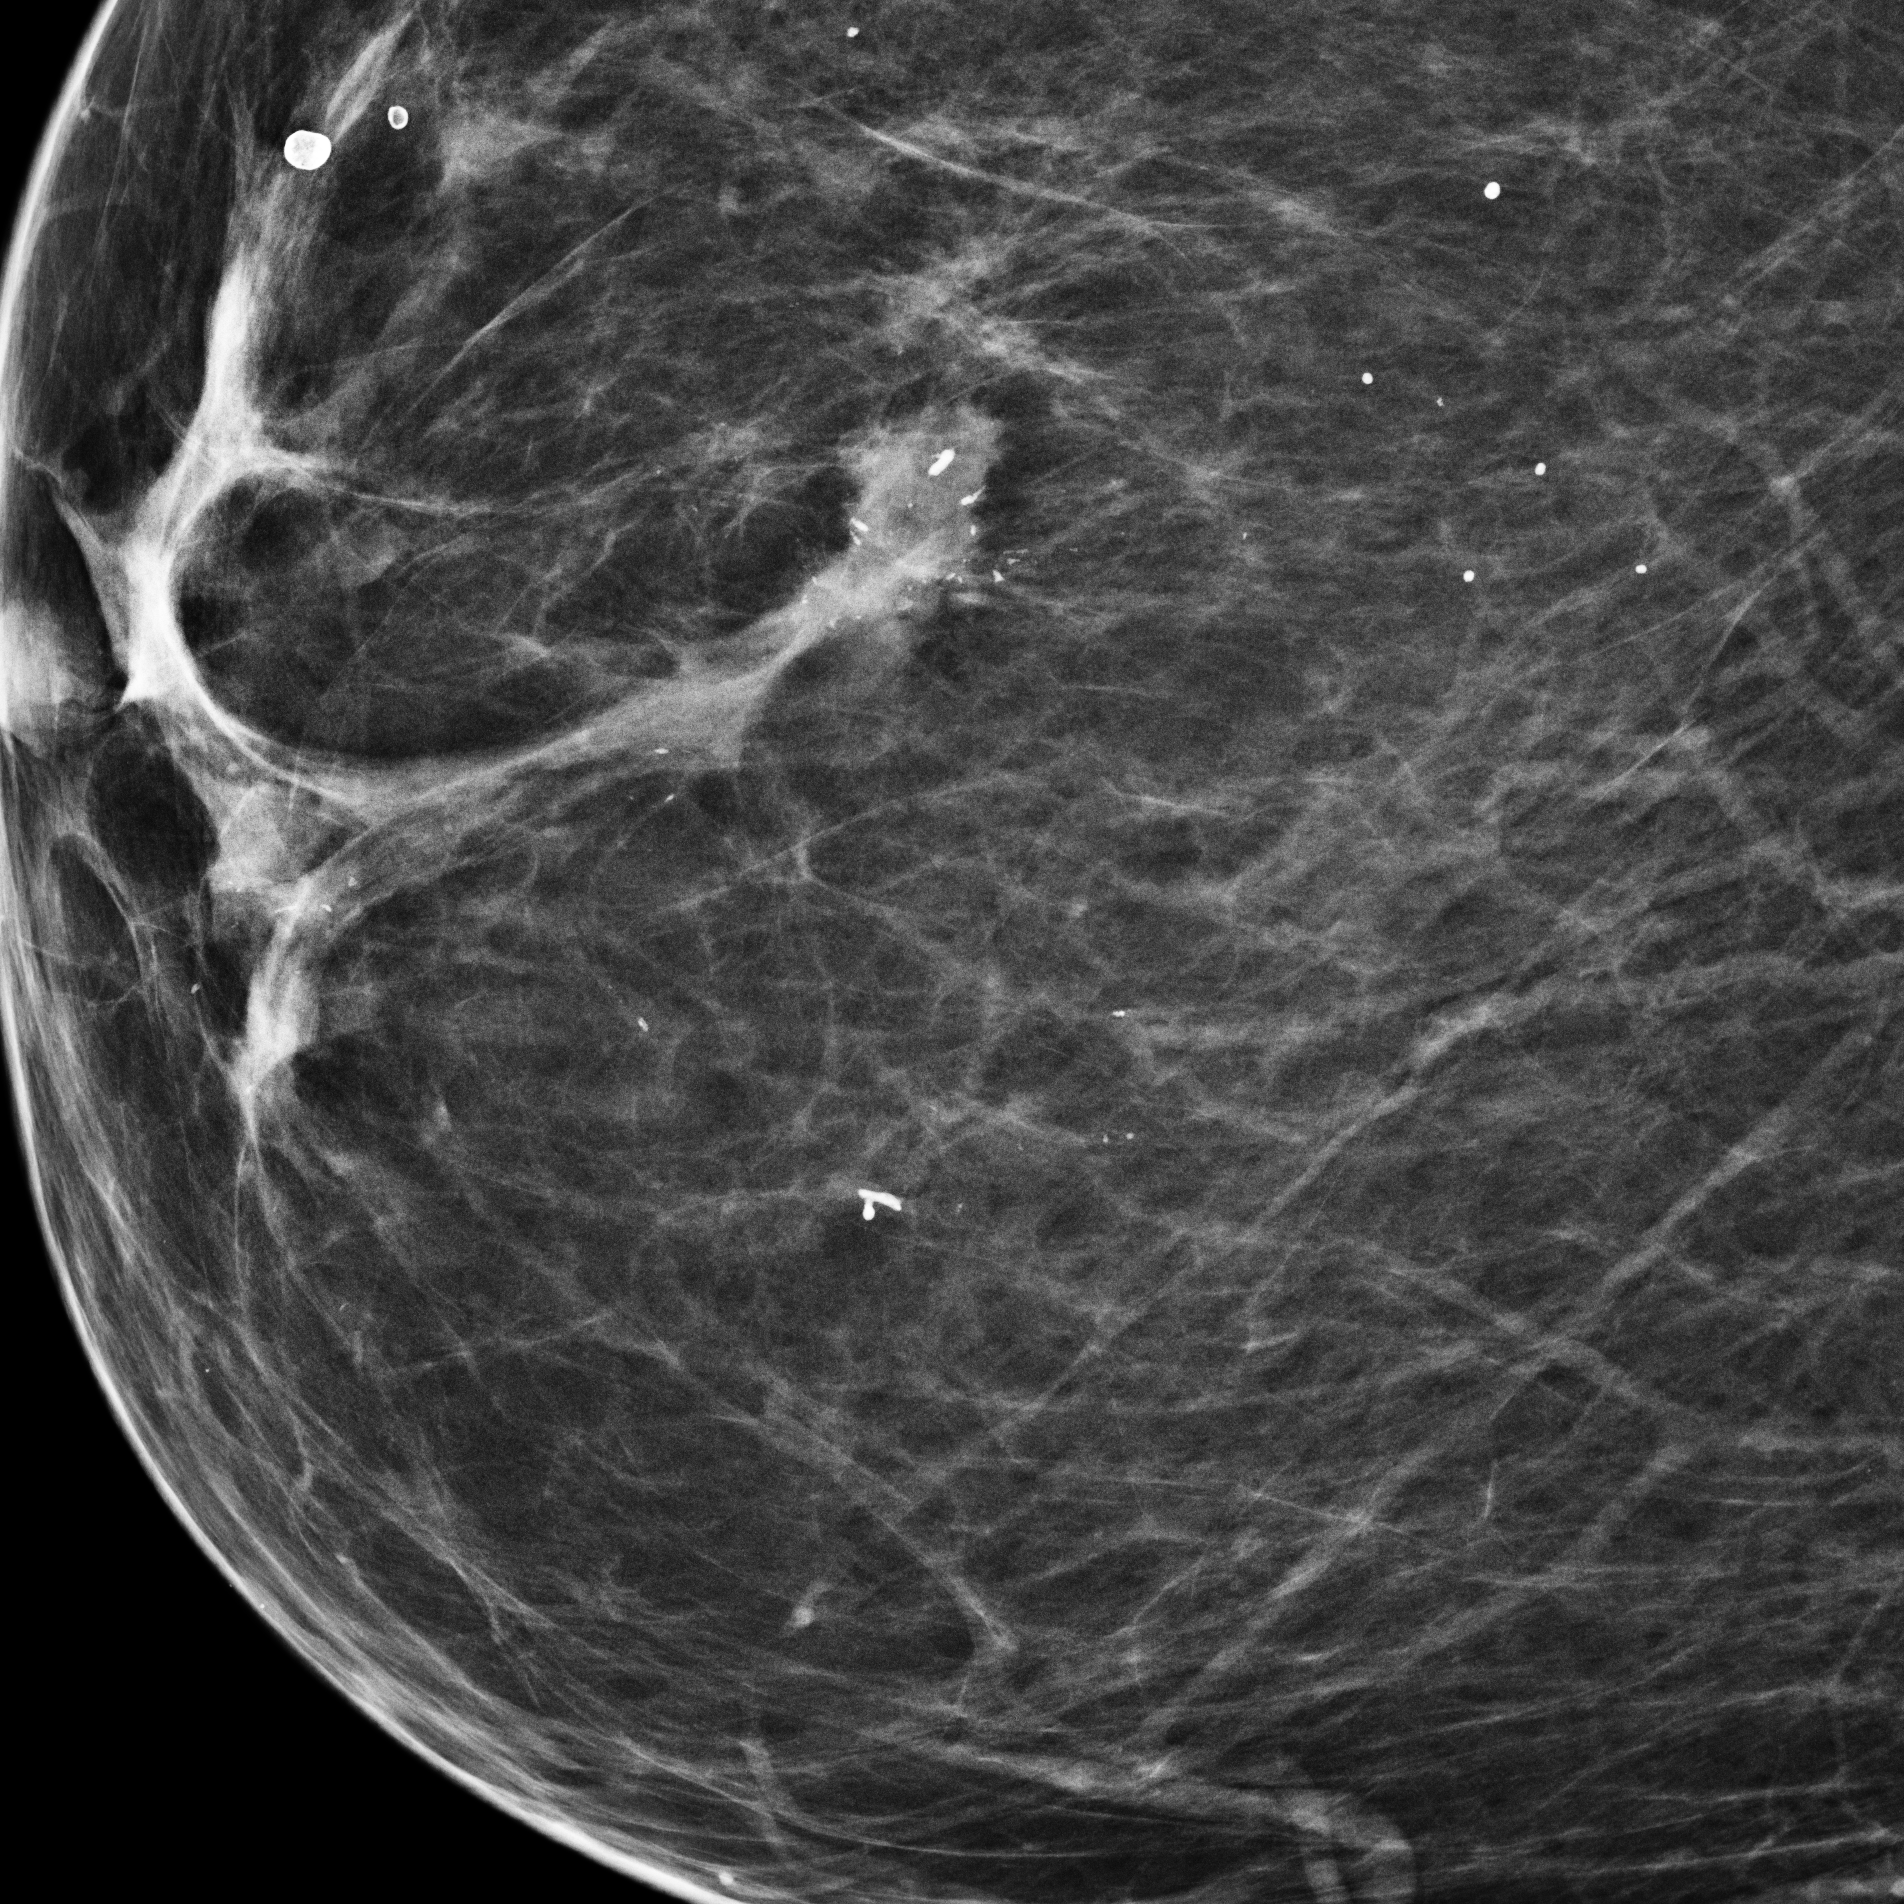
Part of a mammogram, cropped from the full view.
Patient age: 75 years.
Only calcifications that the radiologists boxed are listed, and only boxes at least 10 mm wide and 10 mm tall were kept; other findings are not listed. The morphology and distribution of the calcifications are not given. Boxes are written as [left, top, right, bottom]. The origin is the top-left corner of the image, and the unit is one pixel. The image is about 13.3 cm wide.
In the image, one box marks calcifications, at [215, 367, 1085, 962].
Size of the box: about 61 x 42 mm (width x height).